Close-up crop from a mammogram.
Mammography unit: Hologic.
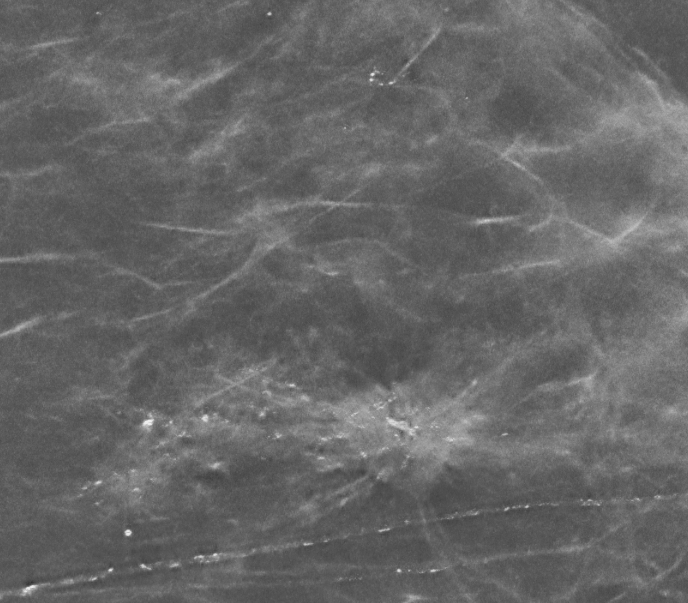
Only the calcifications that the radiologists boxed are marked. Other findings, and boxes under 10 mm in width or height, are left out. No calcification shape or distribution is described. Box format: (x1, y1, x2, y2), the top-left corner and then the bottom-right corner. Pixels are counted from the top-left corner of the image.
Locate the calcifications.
Marked: microcalcifications, at (325, 367, 486, 494).